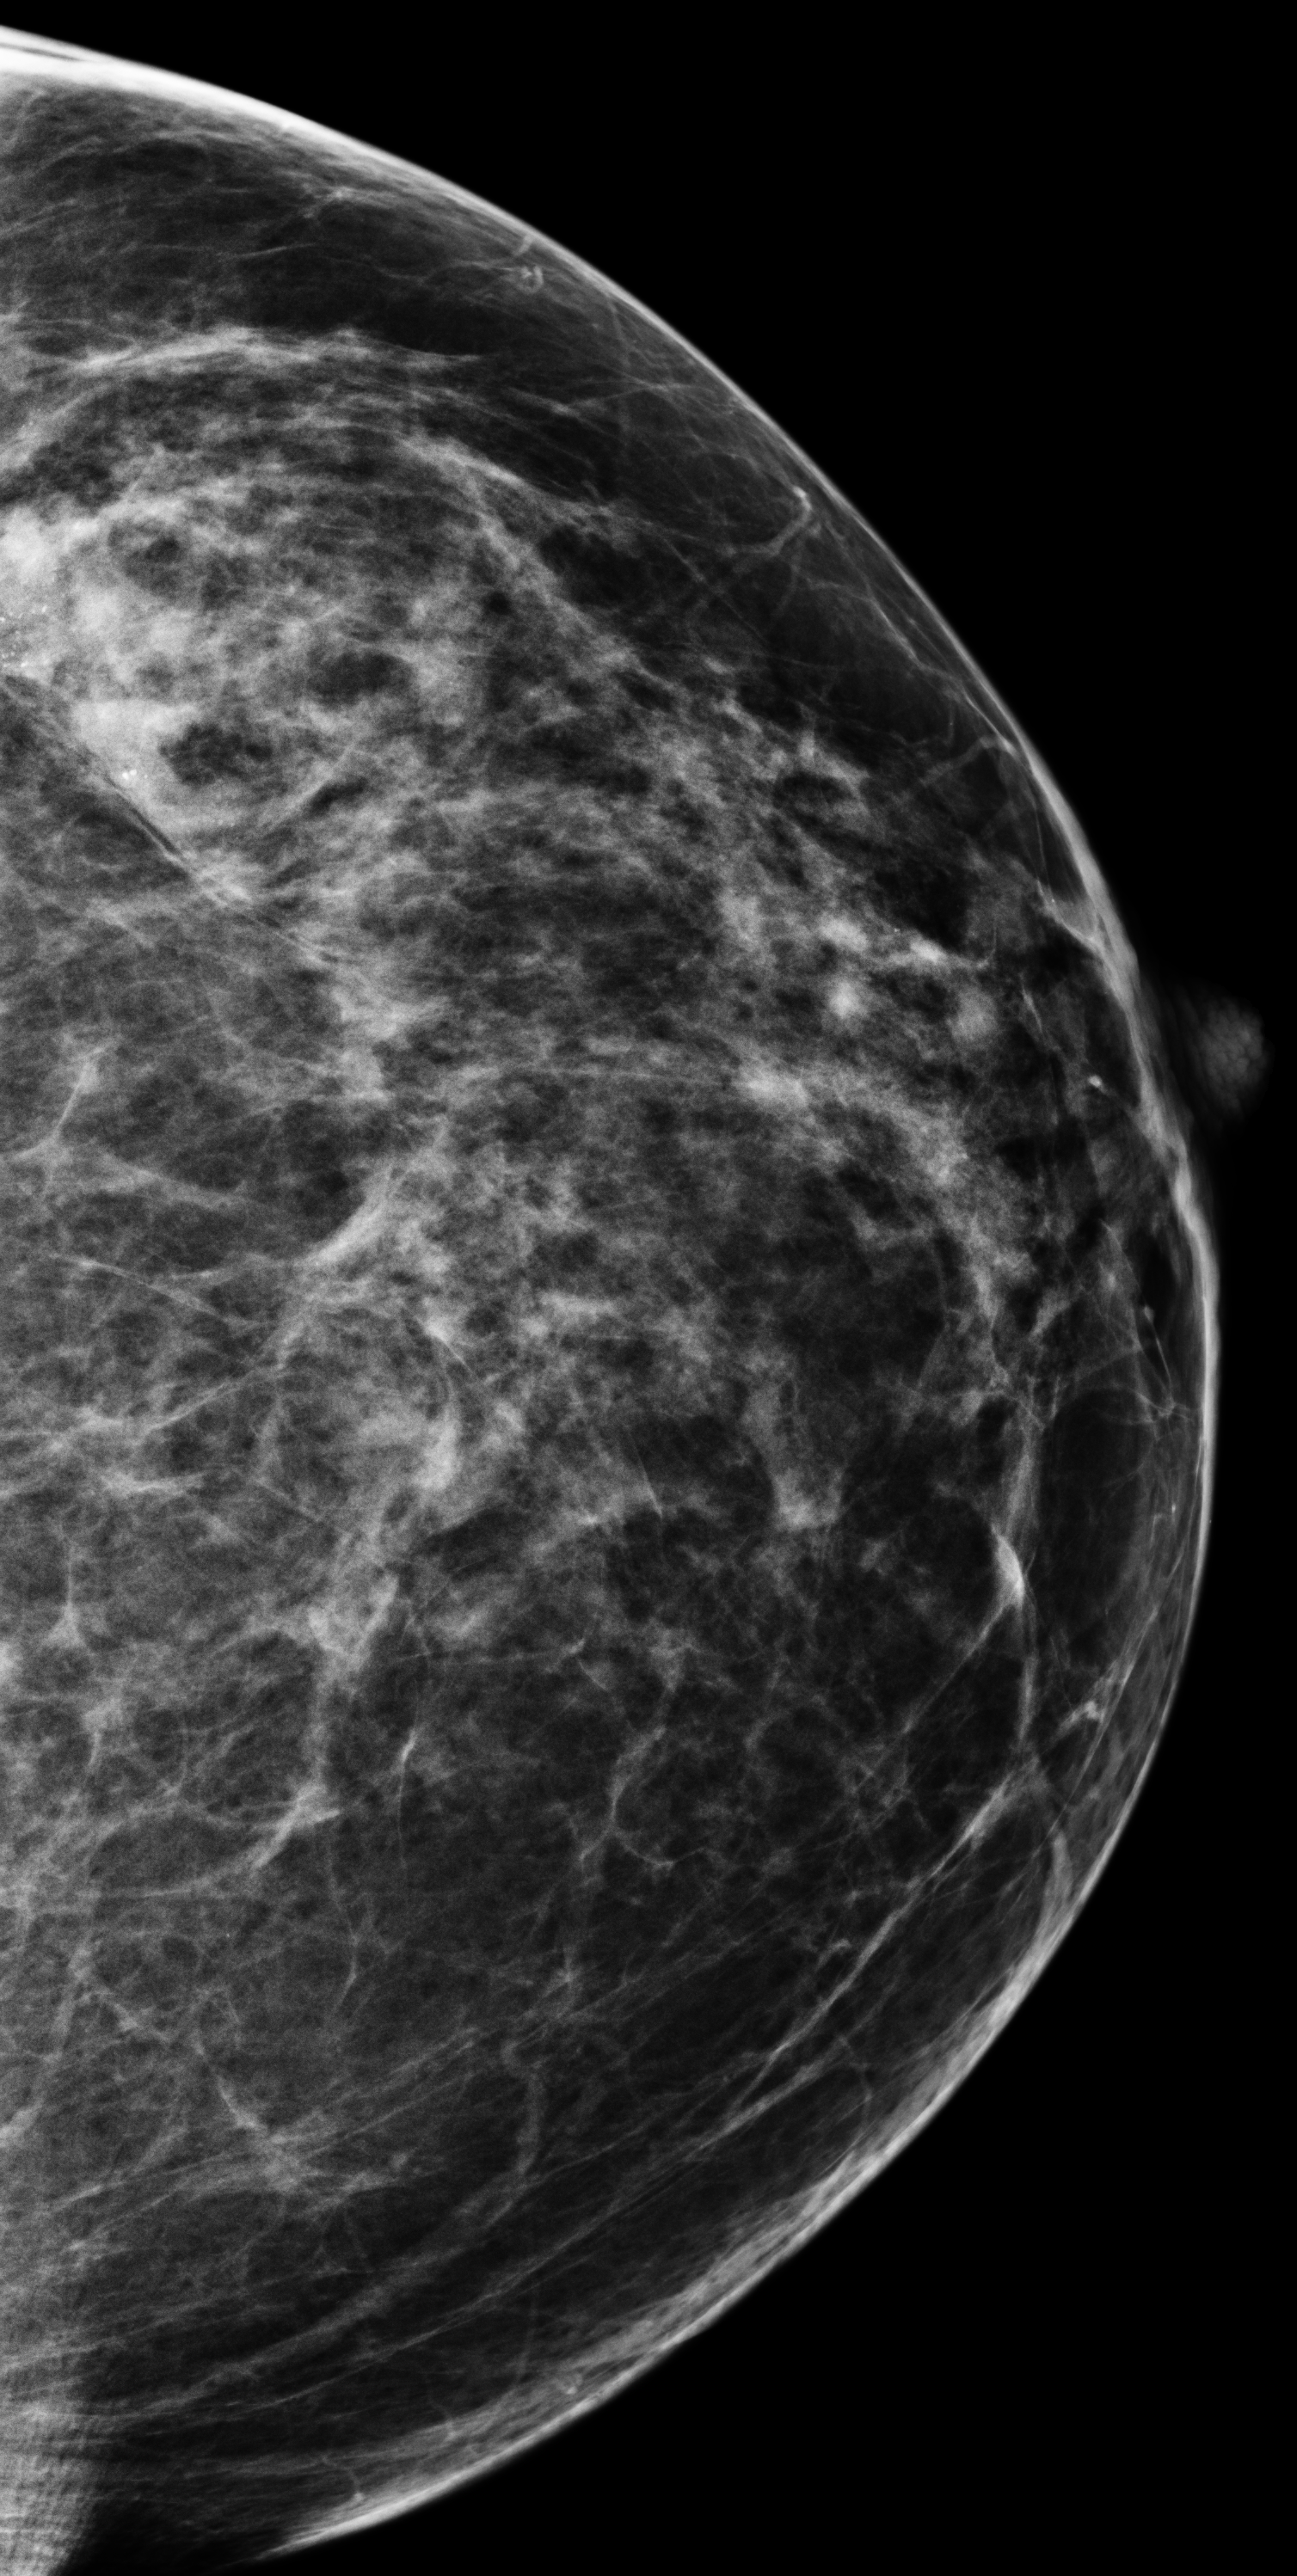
This is the CC view of the left breast.
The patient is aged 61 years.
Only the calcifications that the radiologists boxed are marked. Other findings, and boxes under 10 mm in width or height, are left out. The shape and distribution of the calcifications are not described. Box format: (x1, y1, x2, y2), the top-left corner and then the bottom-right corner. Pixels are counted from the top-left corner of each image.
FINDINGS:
Marked in image 1: microcalcifications, at (10, 479, 307, 869).
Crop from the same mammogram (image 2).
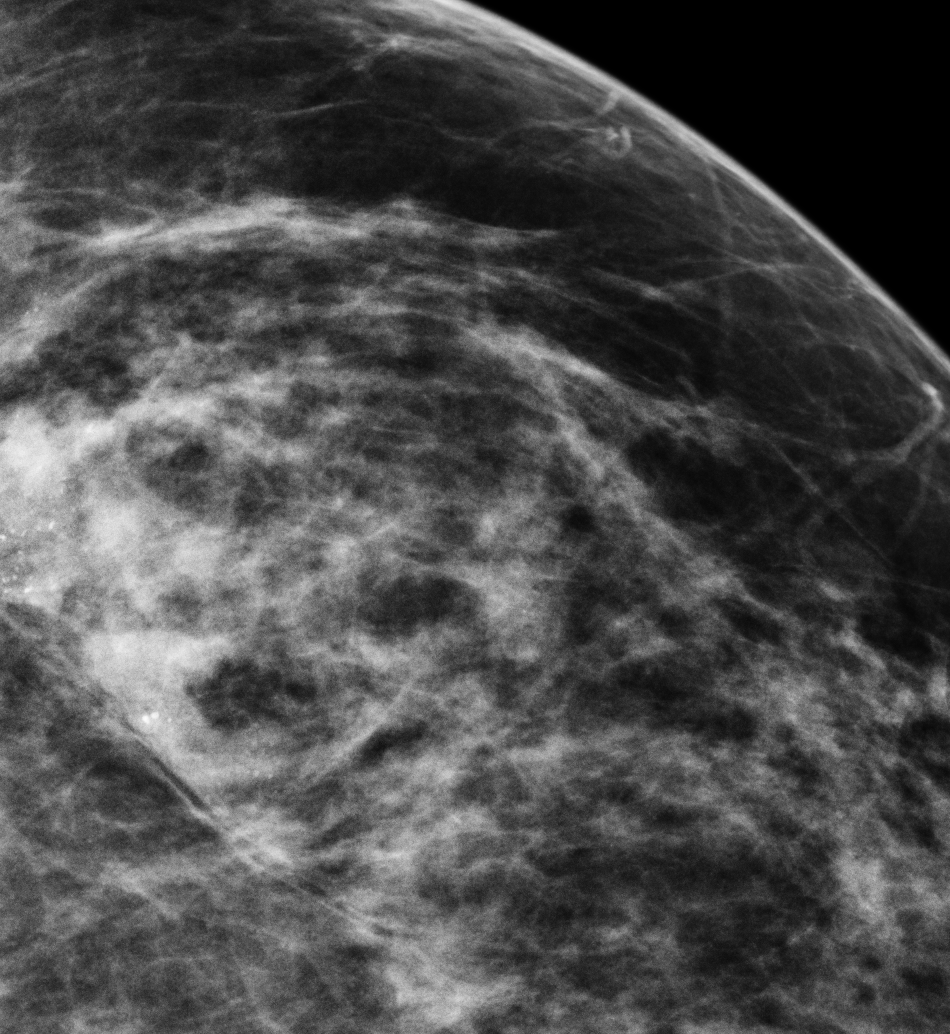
The marked calcifications lie within (12, 374, 357, 828) in image 2.